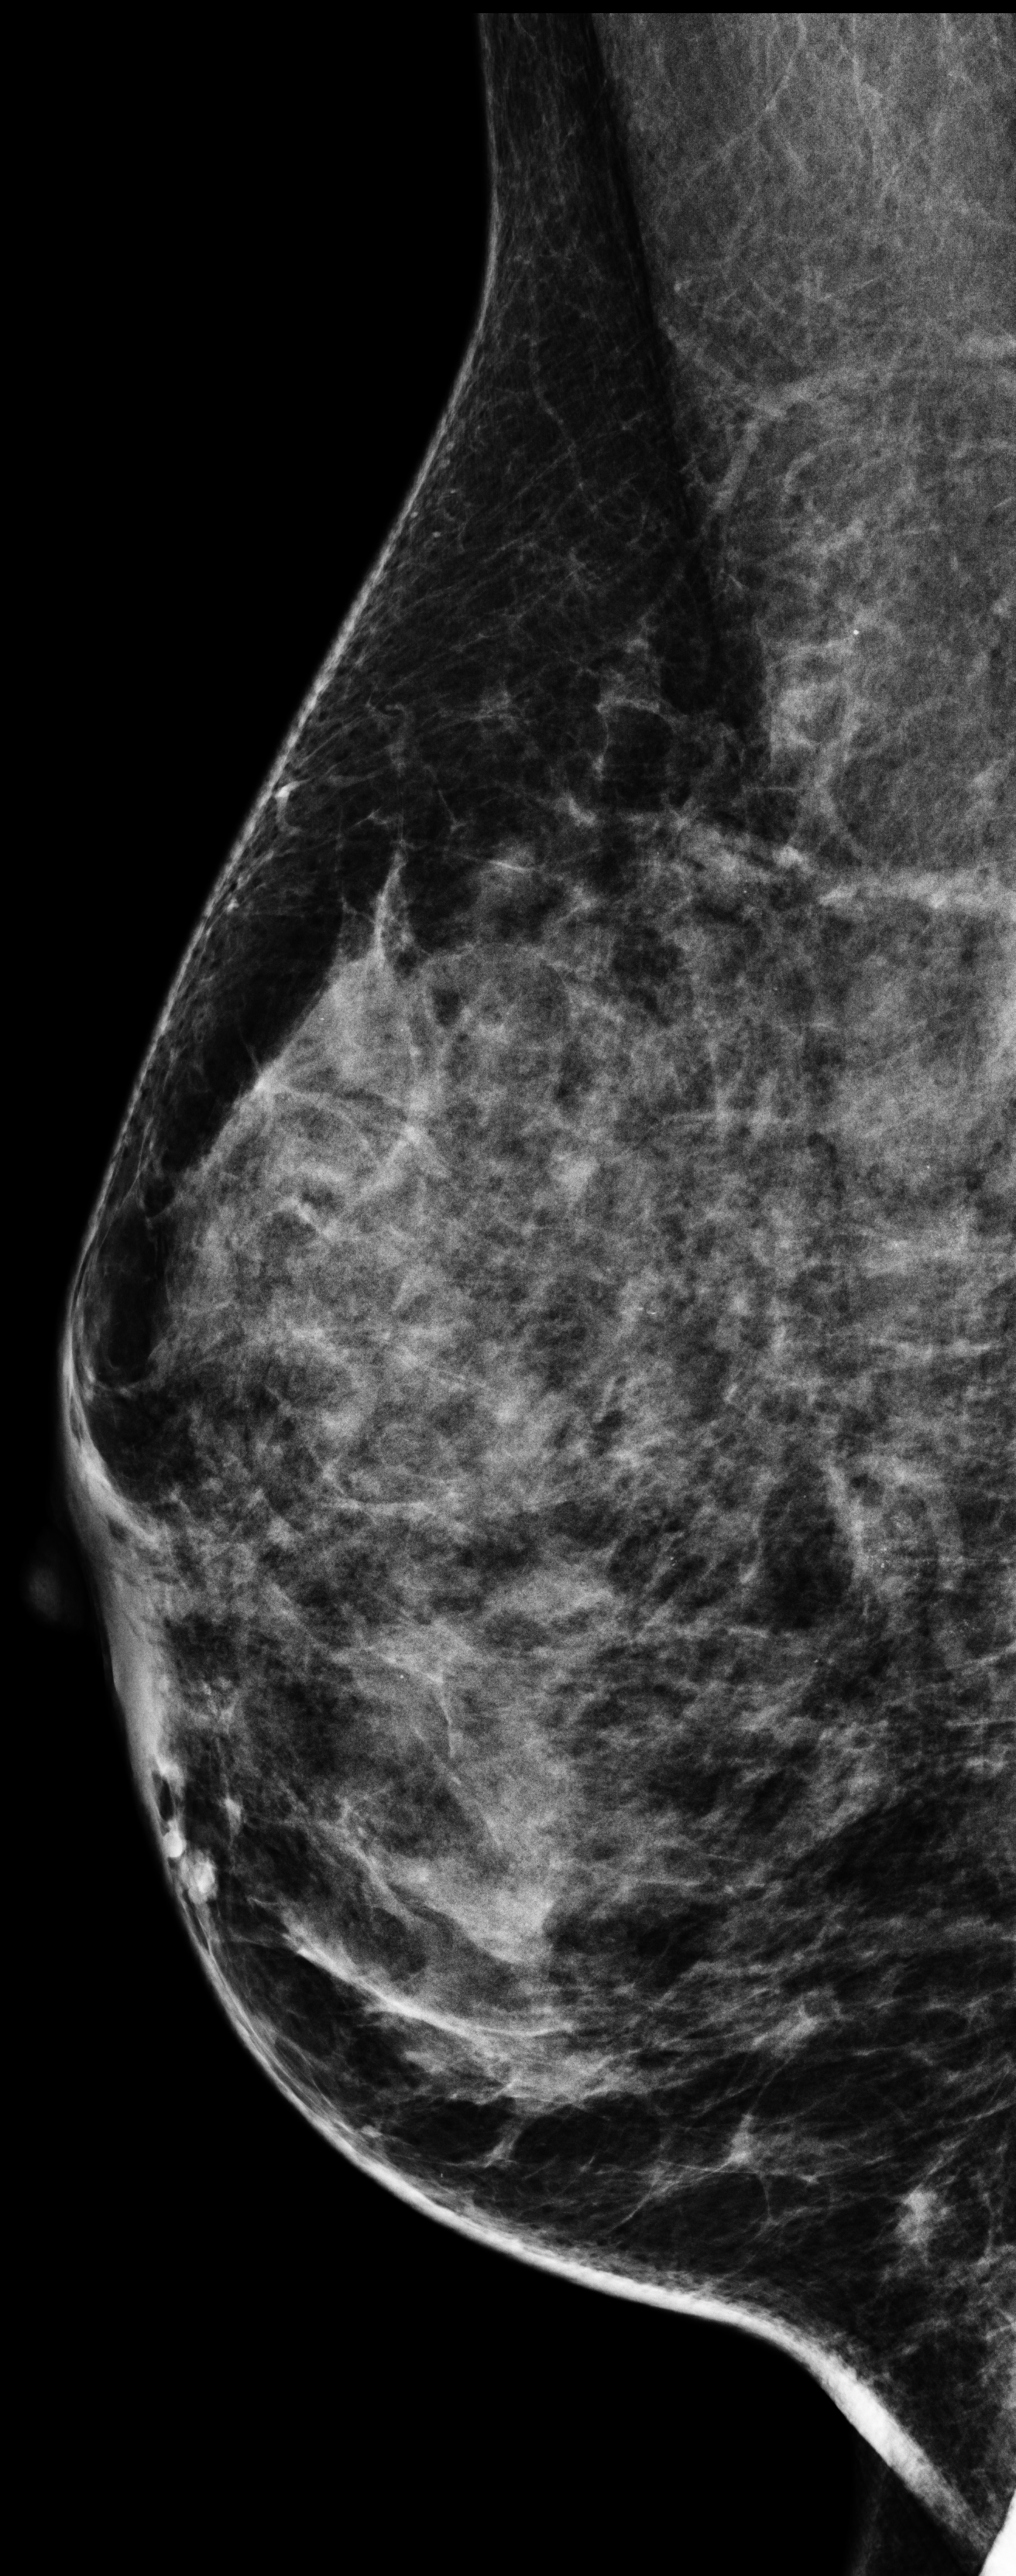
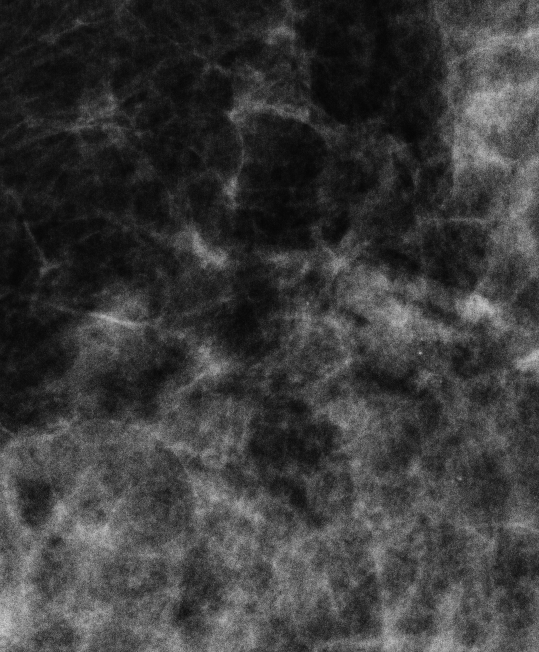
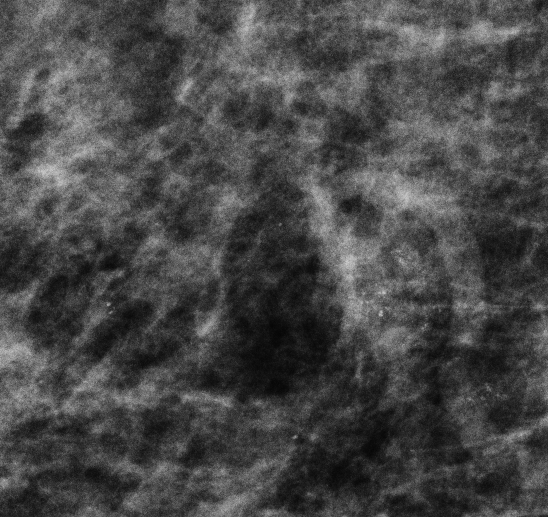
This is the MLO view of the right breast.
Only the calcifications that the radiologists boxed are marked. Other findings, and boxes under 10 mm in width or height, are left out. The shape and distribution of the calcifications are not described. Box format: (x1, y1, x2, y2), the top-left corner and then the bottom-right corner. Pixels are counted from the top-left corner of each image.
In image 1, two boxes mark calcifications, at (541, 773, 810, 989) and (780, 1478, 987, 1690).
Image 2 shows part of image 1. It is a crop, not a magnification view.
Within this crop (image 2) the box around the marked calcifications lies at (156, 200, 504, 479).
Image 2 contains the first of the boxes listed for image 1.
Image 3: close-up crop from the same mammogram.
The marked calcifications lie within (248, 200, 516, 475) in image 3.
Image 3 contains the second of the boxes listed for image 1.